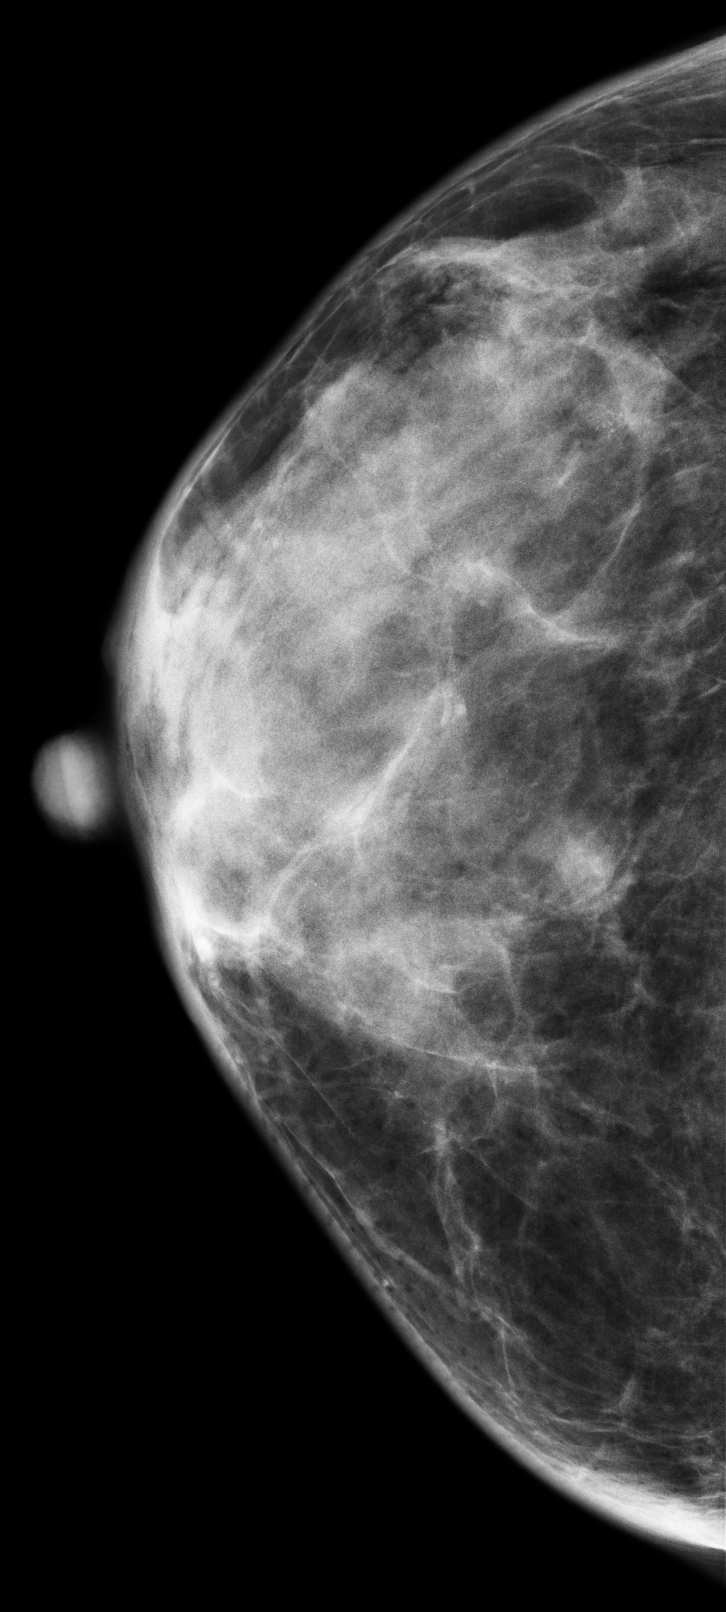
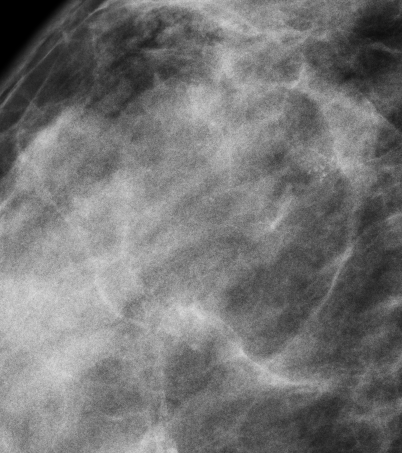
CC view, right breast, digital mammogram.
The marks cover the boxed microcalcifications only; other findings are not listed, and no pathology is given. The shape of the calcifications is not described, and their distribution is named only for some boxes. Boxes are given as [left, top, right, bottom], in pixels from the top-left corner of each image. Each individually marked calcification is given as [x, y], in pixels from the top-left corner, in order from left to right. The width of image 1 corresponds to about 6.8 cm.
The radiologists marked a microcalcification cluster in image 1: [577, 400, 641, 447].
Size of the box: about 6 x 4 mm (width x height).
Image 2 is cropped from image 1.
The marked calcifications lie within [289, 144, 353, 191] in image 2.
6 individual microcalcifications are marked in image 2: [309, 171], [316, 169], [321, 179], [322, 167], [324, 175], [332, 158].